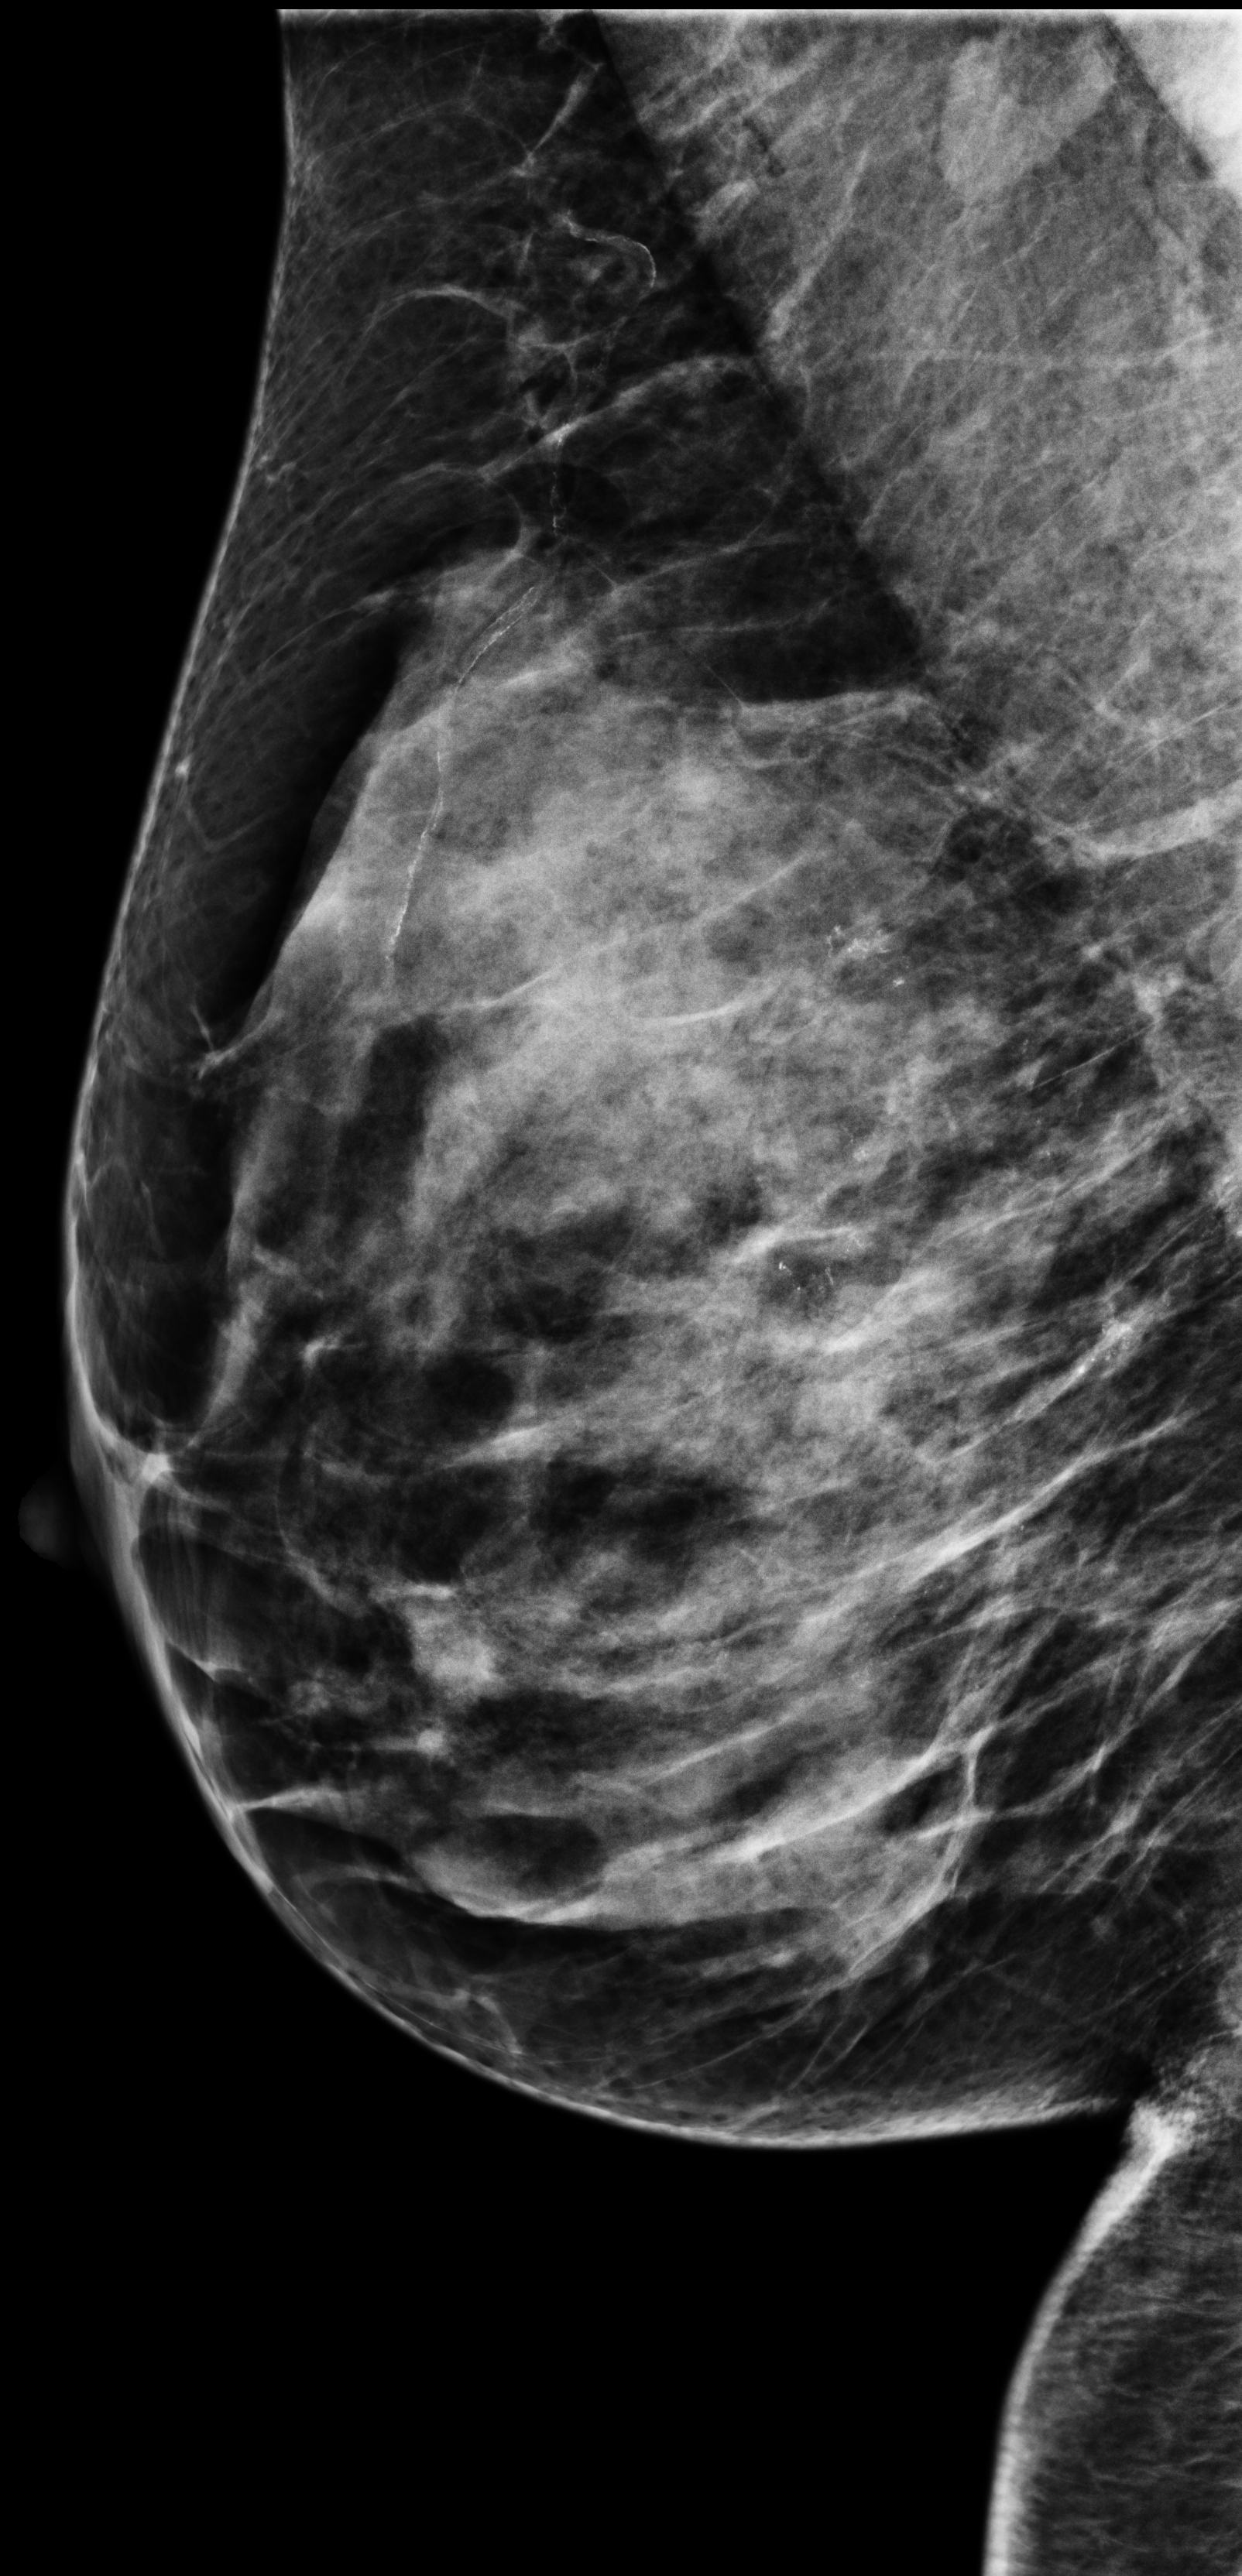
Mediolateral oblique (MLO) view, right breast, digital mammogram.
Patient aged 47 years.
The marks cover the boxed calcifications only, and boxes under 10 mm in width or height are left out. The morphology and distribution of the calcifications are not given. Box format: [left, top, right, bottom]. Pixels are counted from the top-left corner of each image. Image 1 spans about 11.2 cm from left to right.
In image 1, one box marks calcifications, at [743, 837, 1176, 1429].
Size of the box: about 39 x 54 mm (width x height).
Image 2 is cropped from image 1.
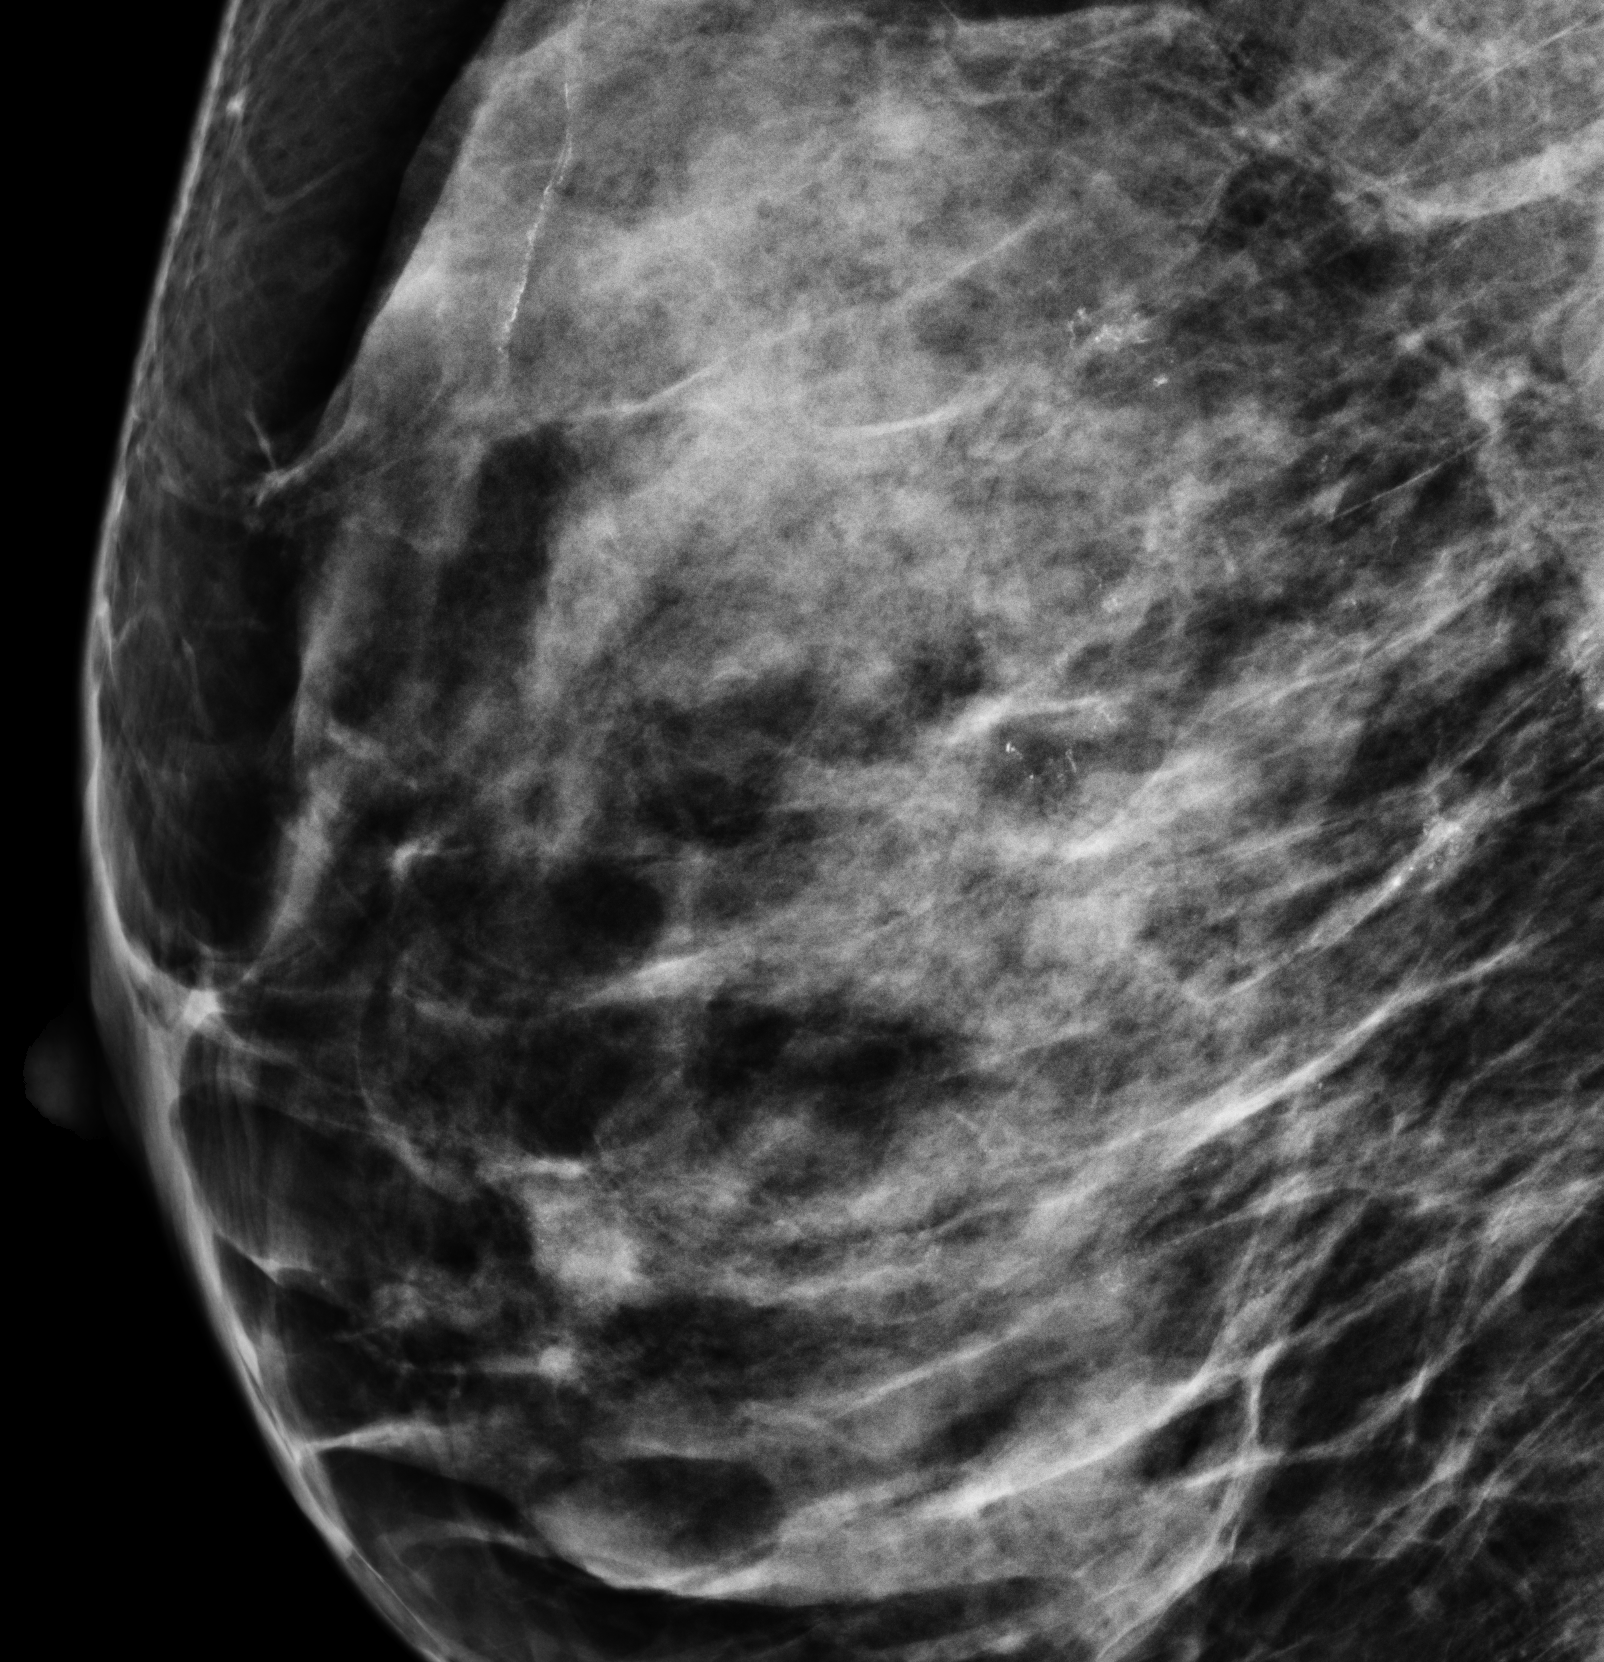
Marked in image 2: calcifications, at [960, 193, 1519, 958].